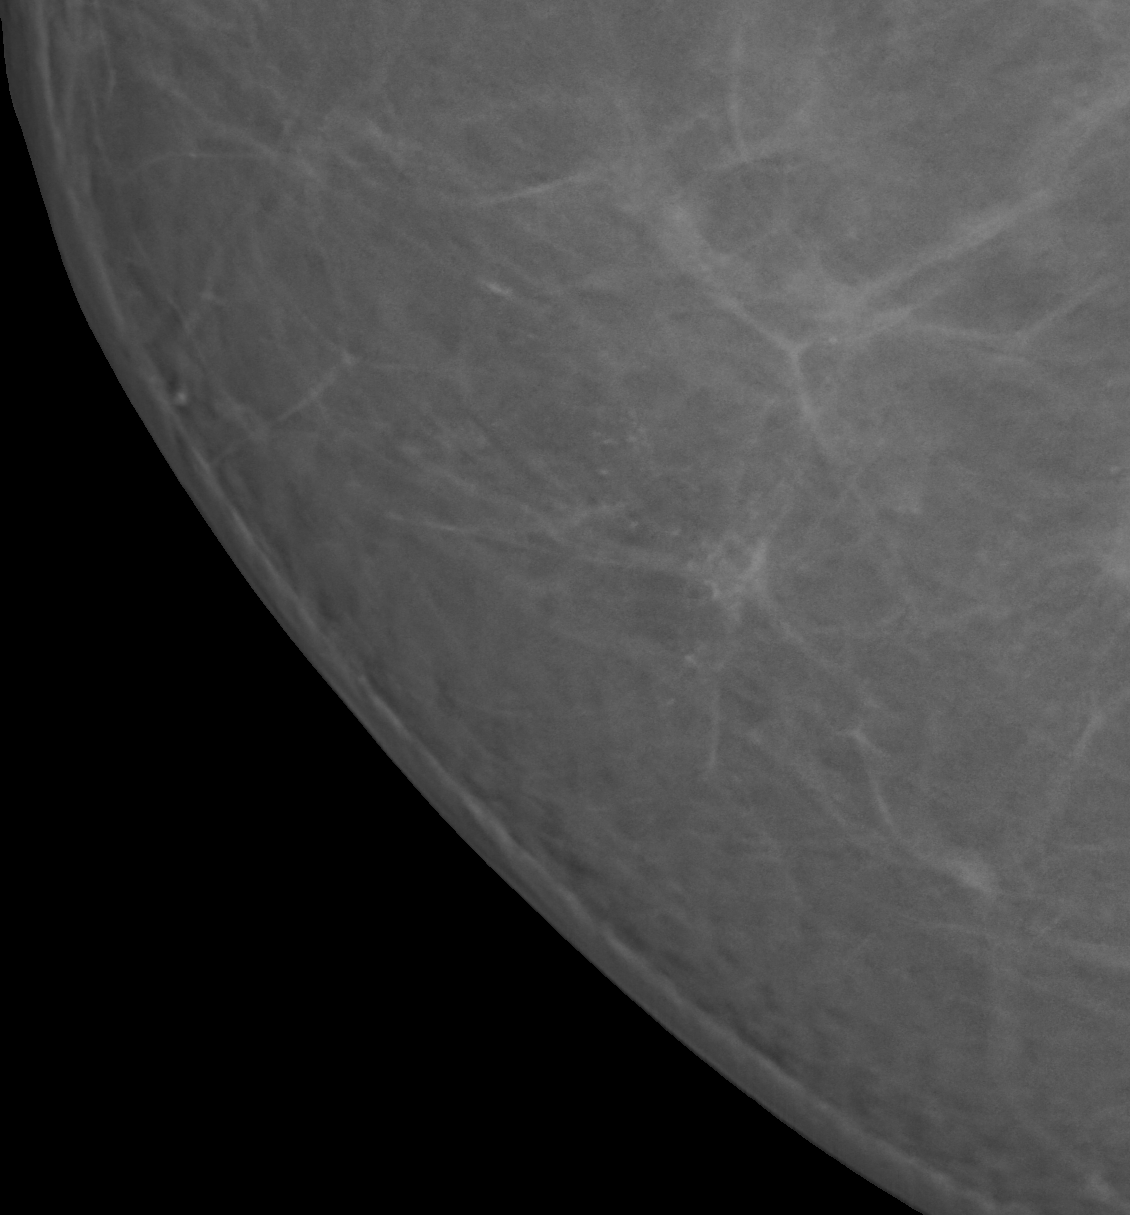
Part of a mammogram, cropped from the full view.
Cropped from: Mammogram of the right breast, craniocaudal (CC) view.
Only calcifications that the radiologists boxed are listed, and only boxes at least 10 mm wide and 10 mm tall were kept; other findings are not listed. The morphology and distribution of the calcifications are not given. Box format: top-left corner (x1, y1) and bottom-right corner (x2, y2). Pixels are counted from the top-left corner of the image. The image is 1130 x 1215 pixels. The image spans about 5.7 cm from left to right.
Marked: calcifications, at {"x1": 586, "y1": 337, "x2": 867, "y2": 687}.
Size of the box: about 14 x 18 mm (width x height).